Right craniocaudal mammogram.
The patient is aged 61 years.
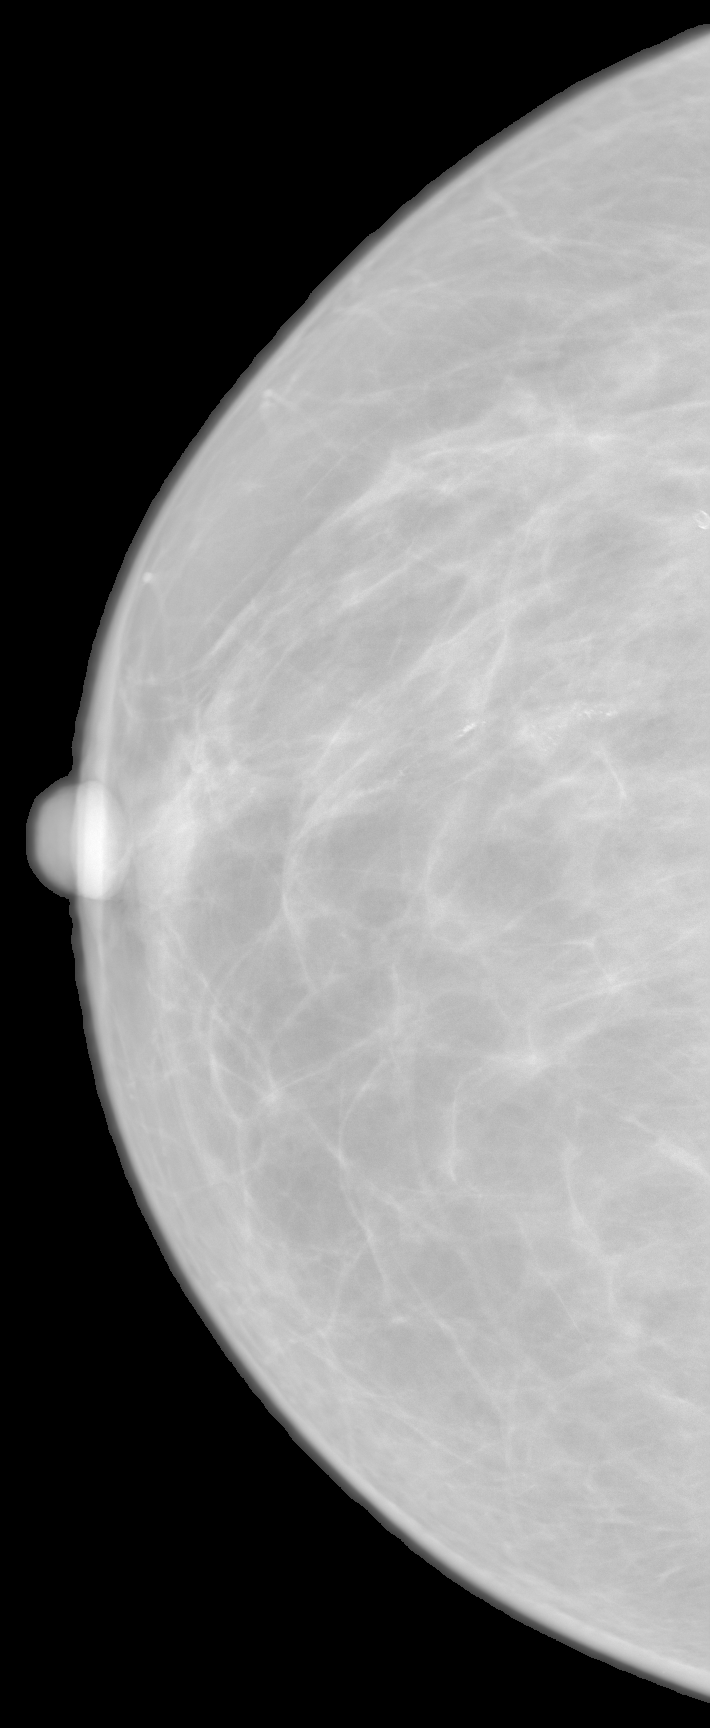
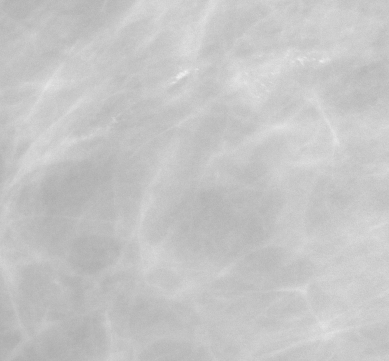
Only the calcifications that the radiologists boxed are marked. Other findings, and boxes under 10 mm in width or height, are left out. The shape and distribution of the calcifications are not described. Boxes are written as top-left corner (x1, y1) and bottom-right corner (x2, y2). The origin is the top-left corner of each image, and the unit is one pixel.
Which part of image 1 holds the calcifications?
In image 1, one box marks microcalcifications, at (x1=421, y1=684, x2=636, y2=798).
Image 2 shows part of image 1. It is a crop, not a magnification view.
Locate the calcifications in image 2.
The marked calcifications lie within (x1=134, y1=31, x2=349, y2=145) in image 2.